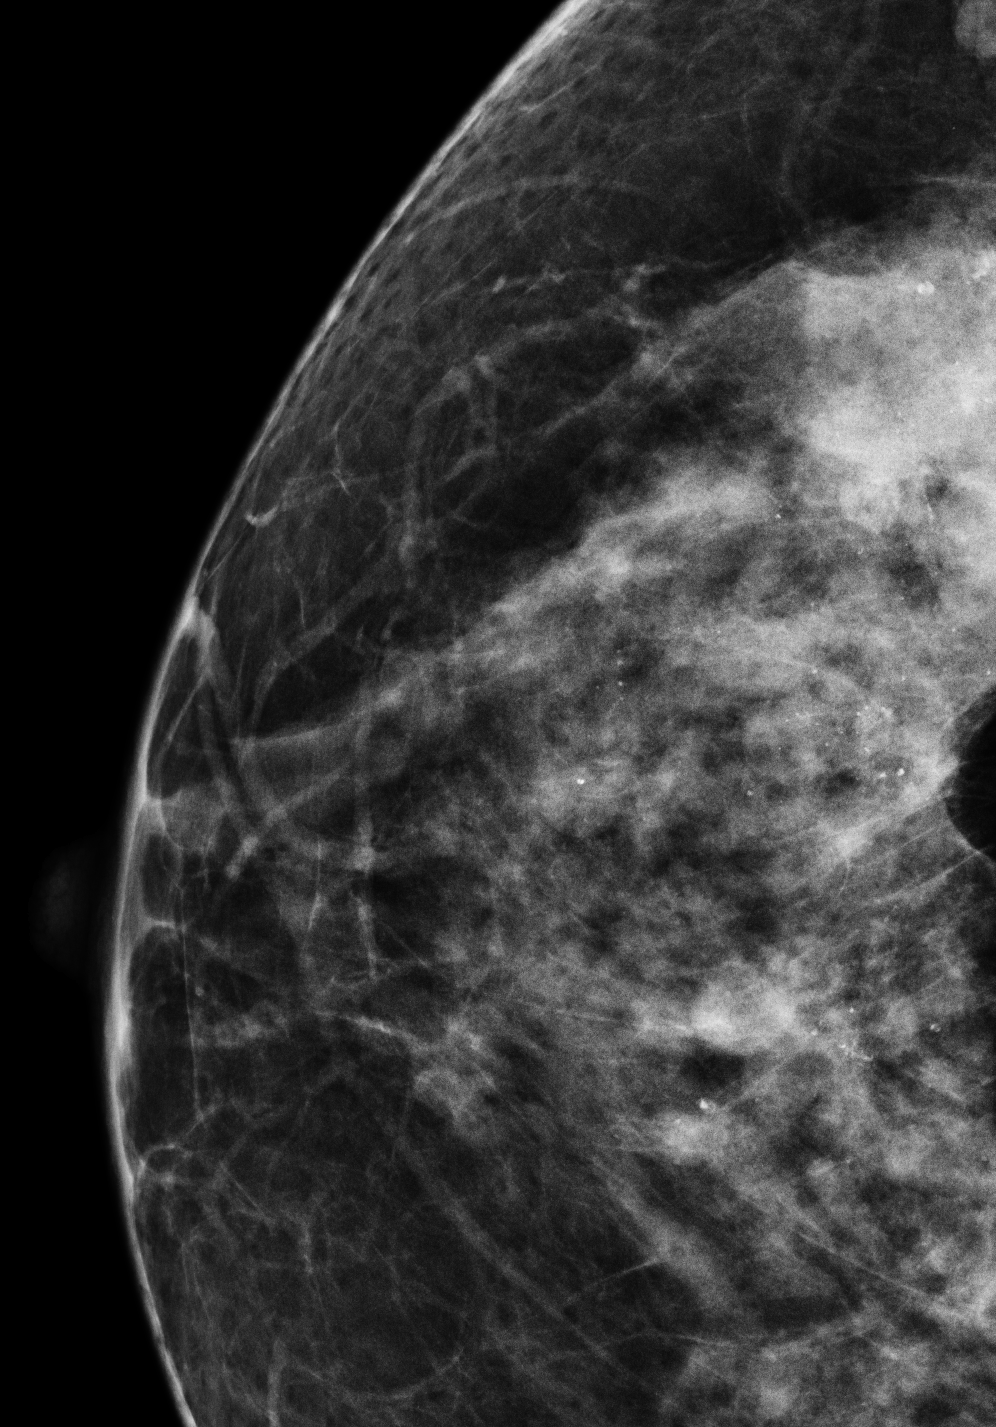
This image is cropped from a mammogram.
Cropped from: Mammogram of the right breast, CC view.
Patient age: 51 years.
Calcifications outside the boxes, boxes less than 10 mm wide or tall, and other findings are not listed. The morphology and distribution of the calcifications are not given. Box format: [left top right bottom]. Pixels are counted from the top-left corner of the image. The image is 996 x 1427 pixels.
In the image, one box marks microcalcifications, at [777 592 943 990].